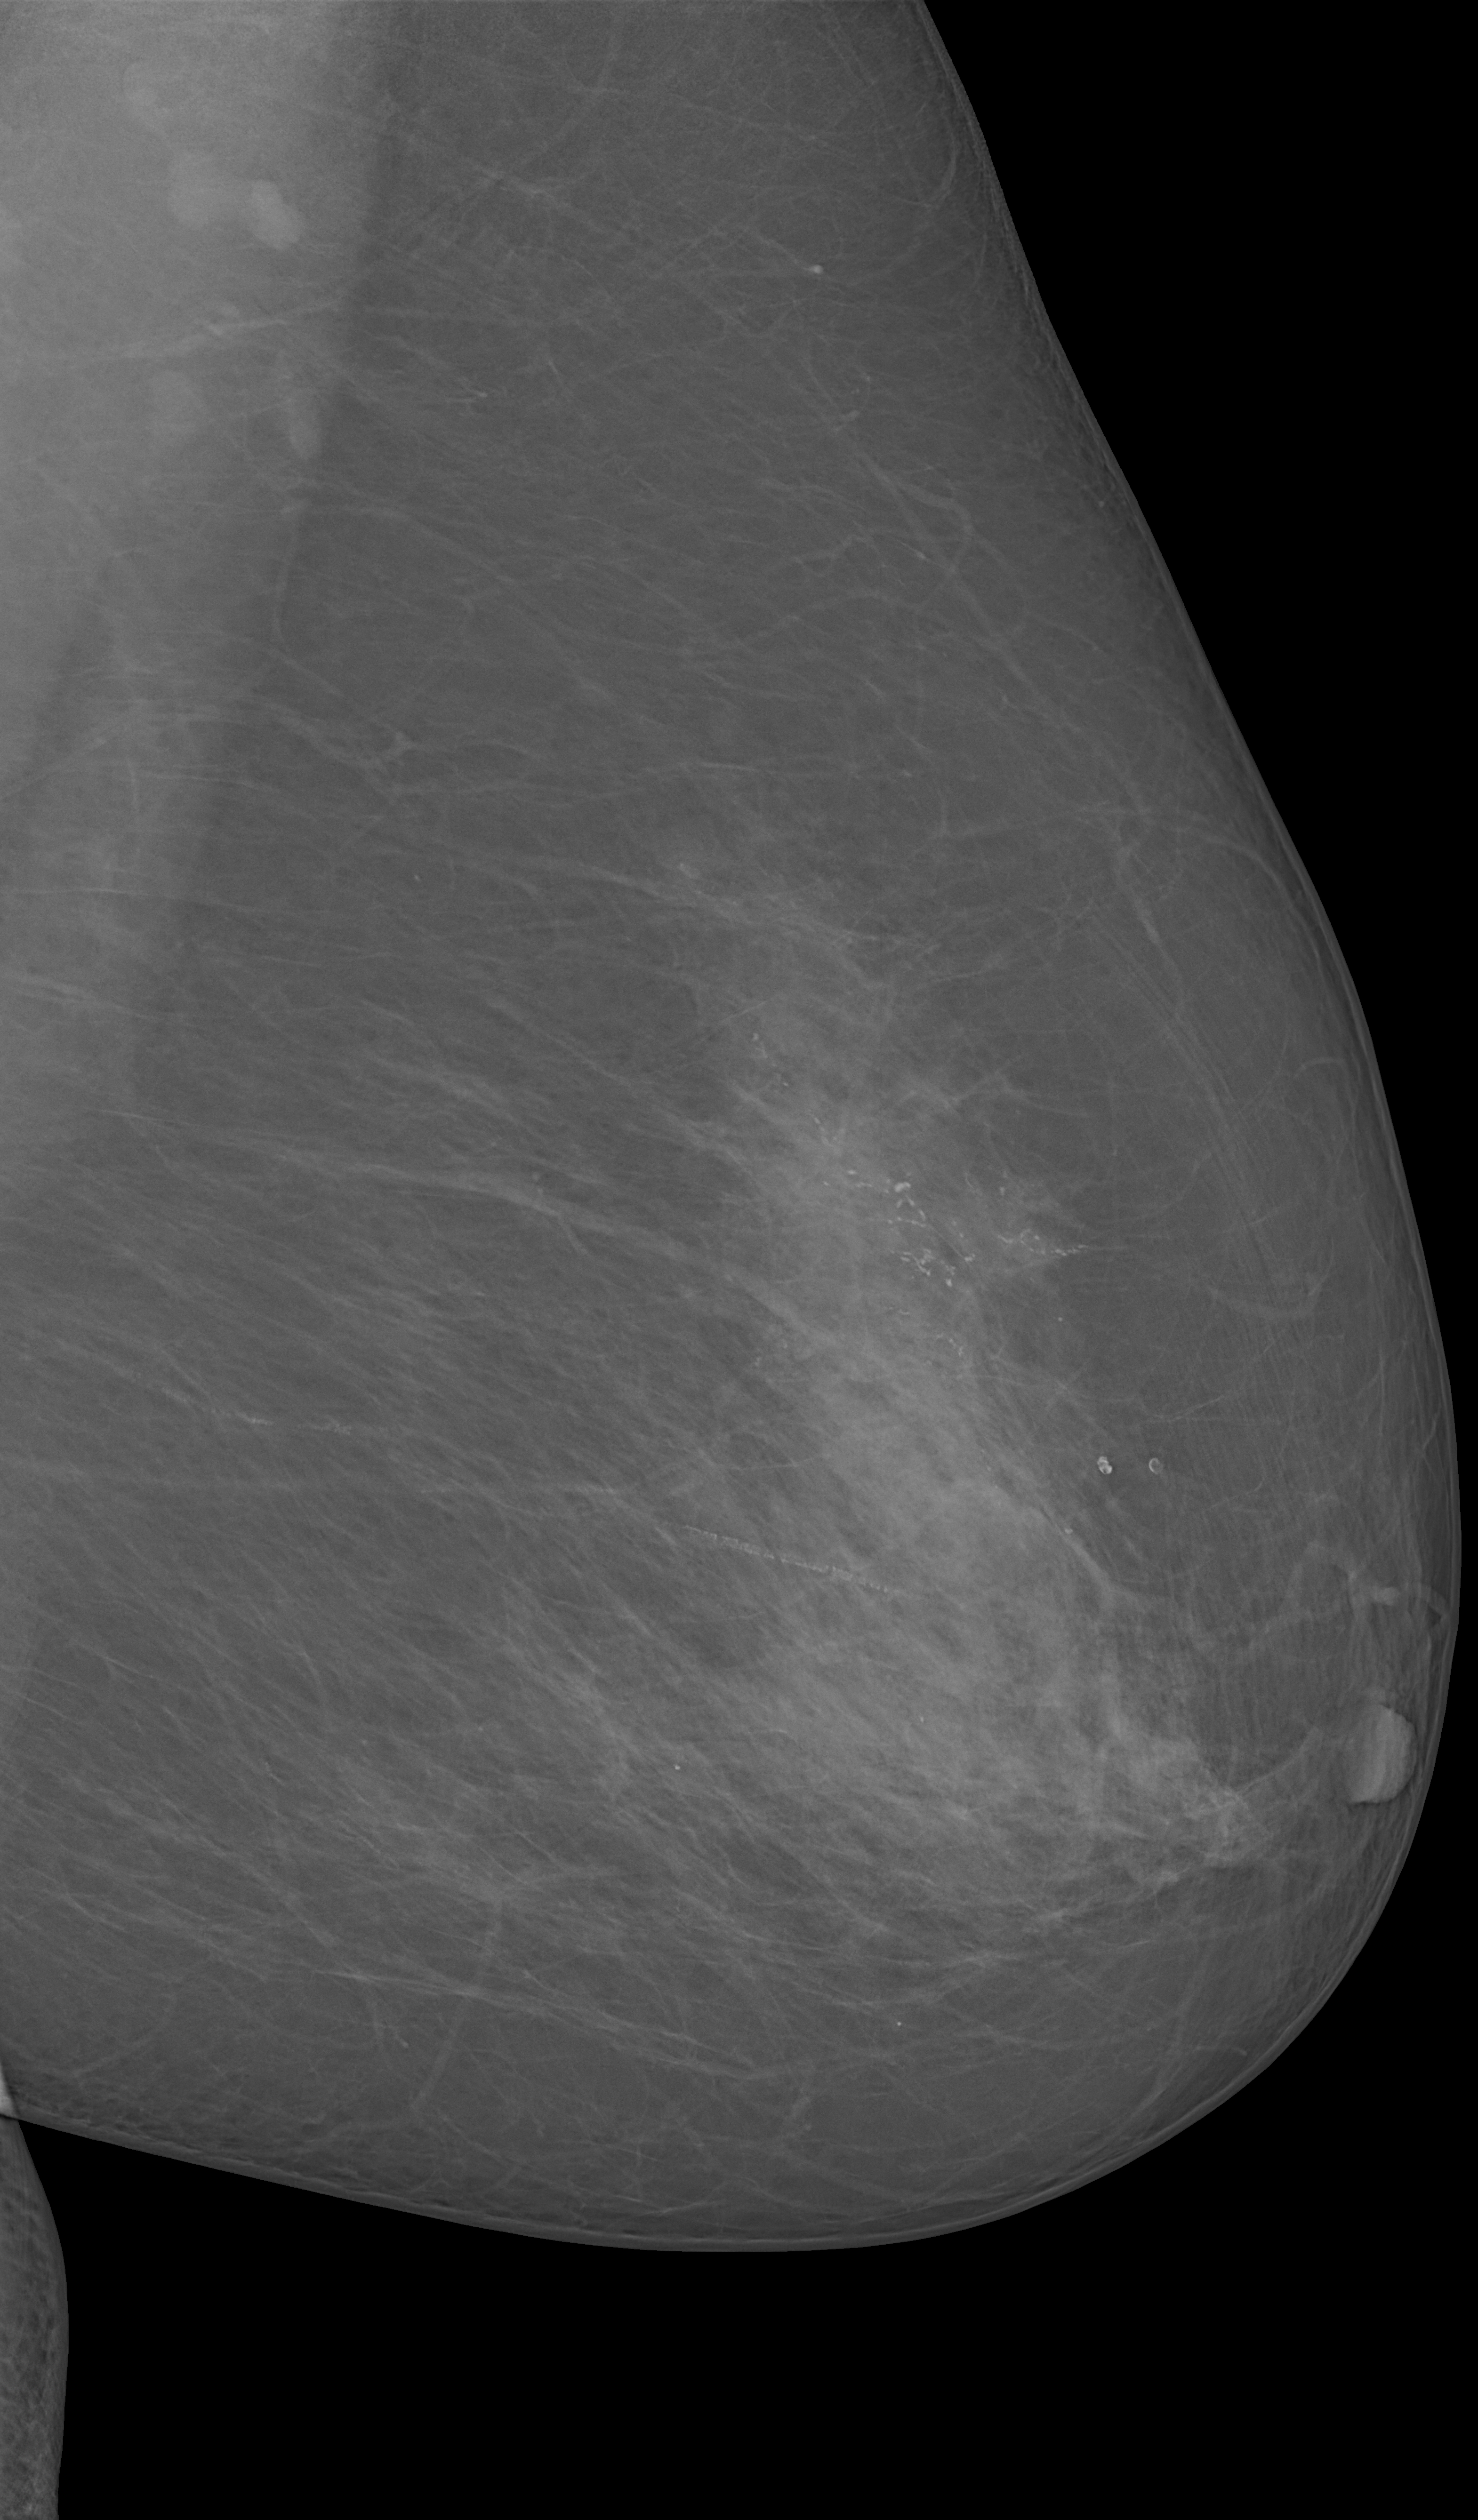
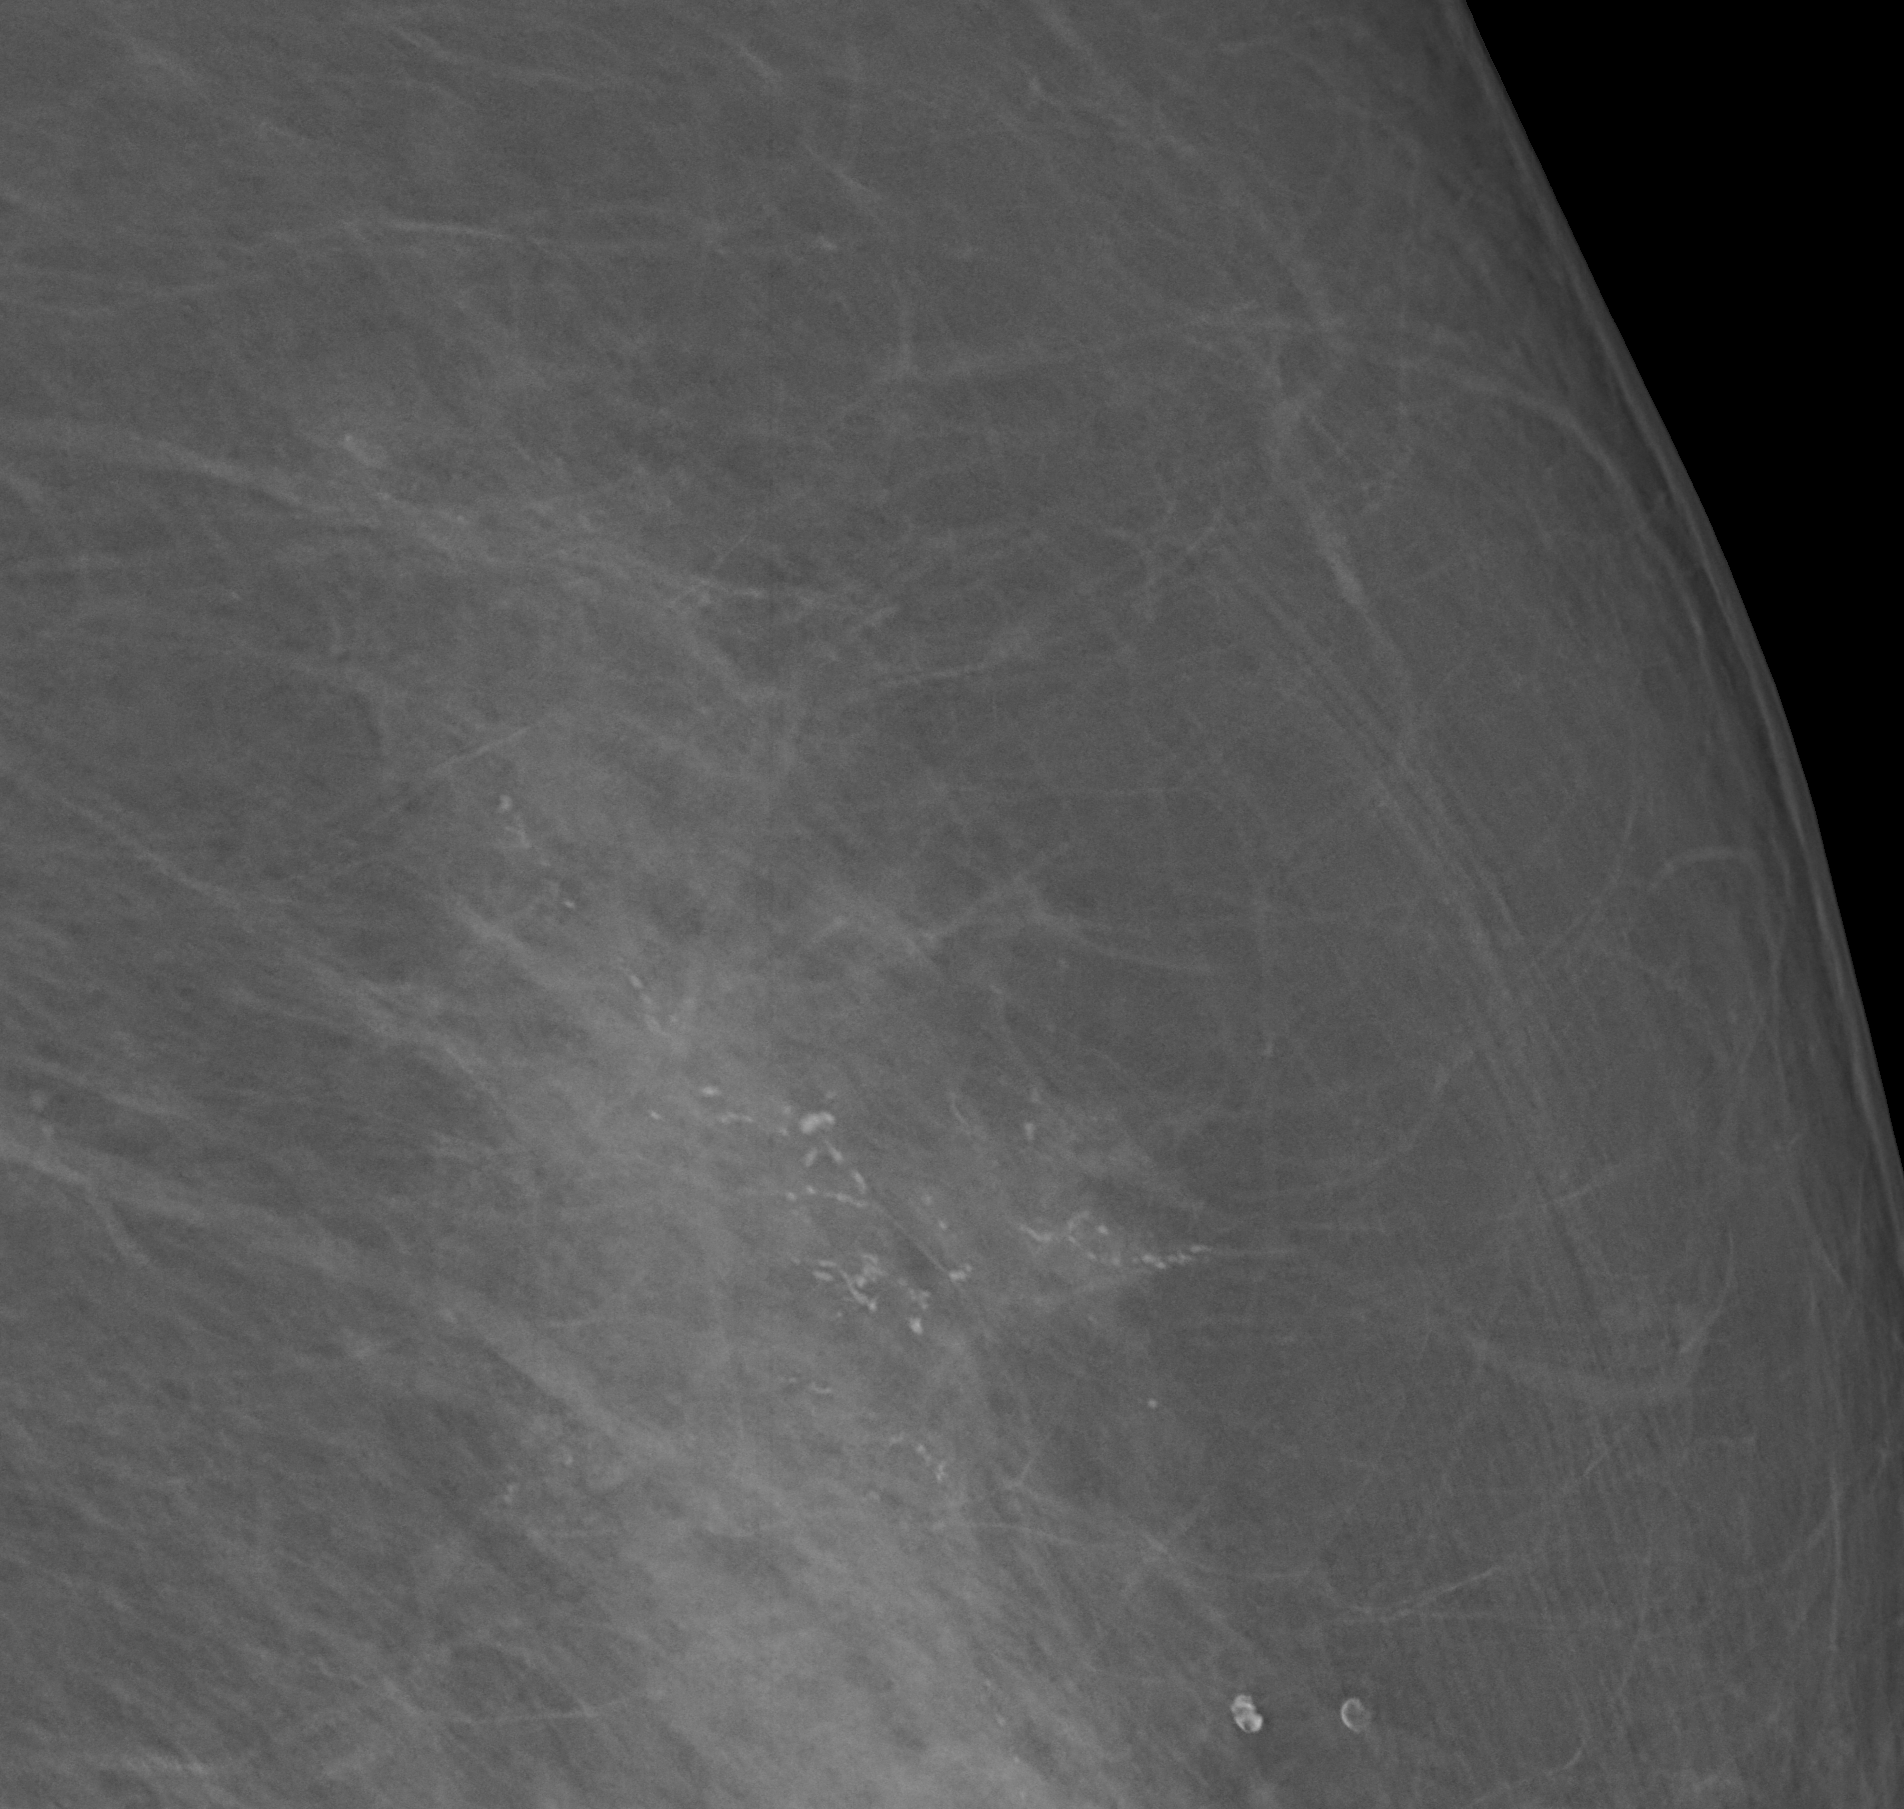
This is the mediolateral oblique view of the left breast.
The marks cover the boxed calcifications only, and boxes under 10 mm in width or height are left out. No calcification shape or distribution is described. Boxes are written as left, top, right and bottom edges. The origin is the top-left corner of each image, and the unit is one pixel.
Marked microcalcifications in image 1: {"left": 716, "top": 992, "right": 1088, "bottom": 1396}
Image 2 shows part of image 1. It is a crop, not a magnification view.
Marked microcalcifications in image 2: {"left": 422, "top": 707, "right": 1211, "bottom": 1567}